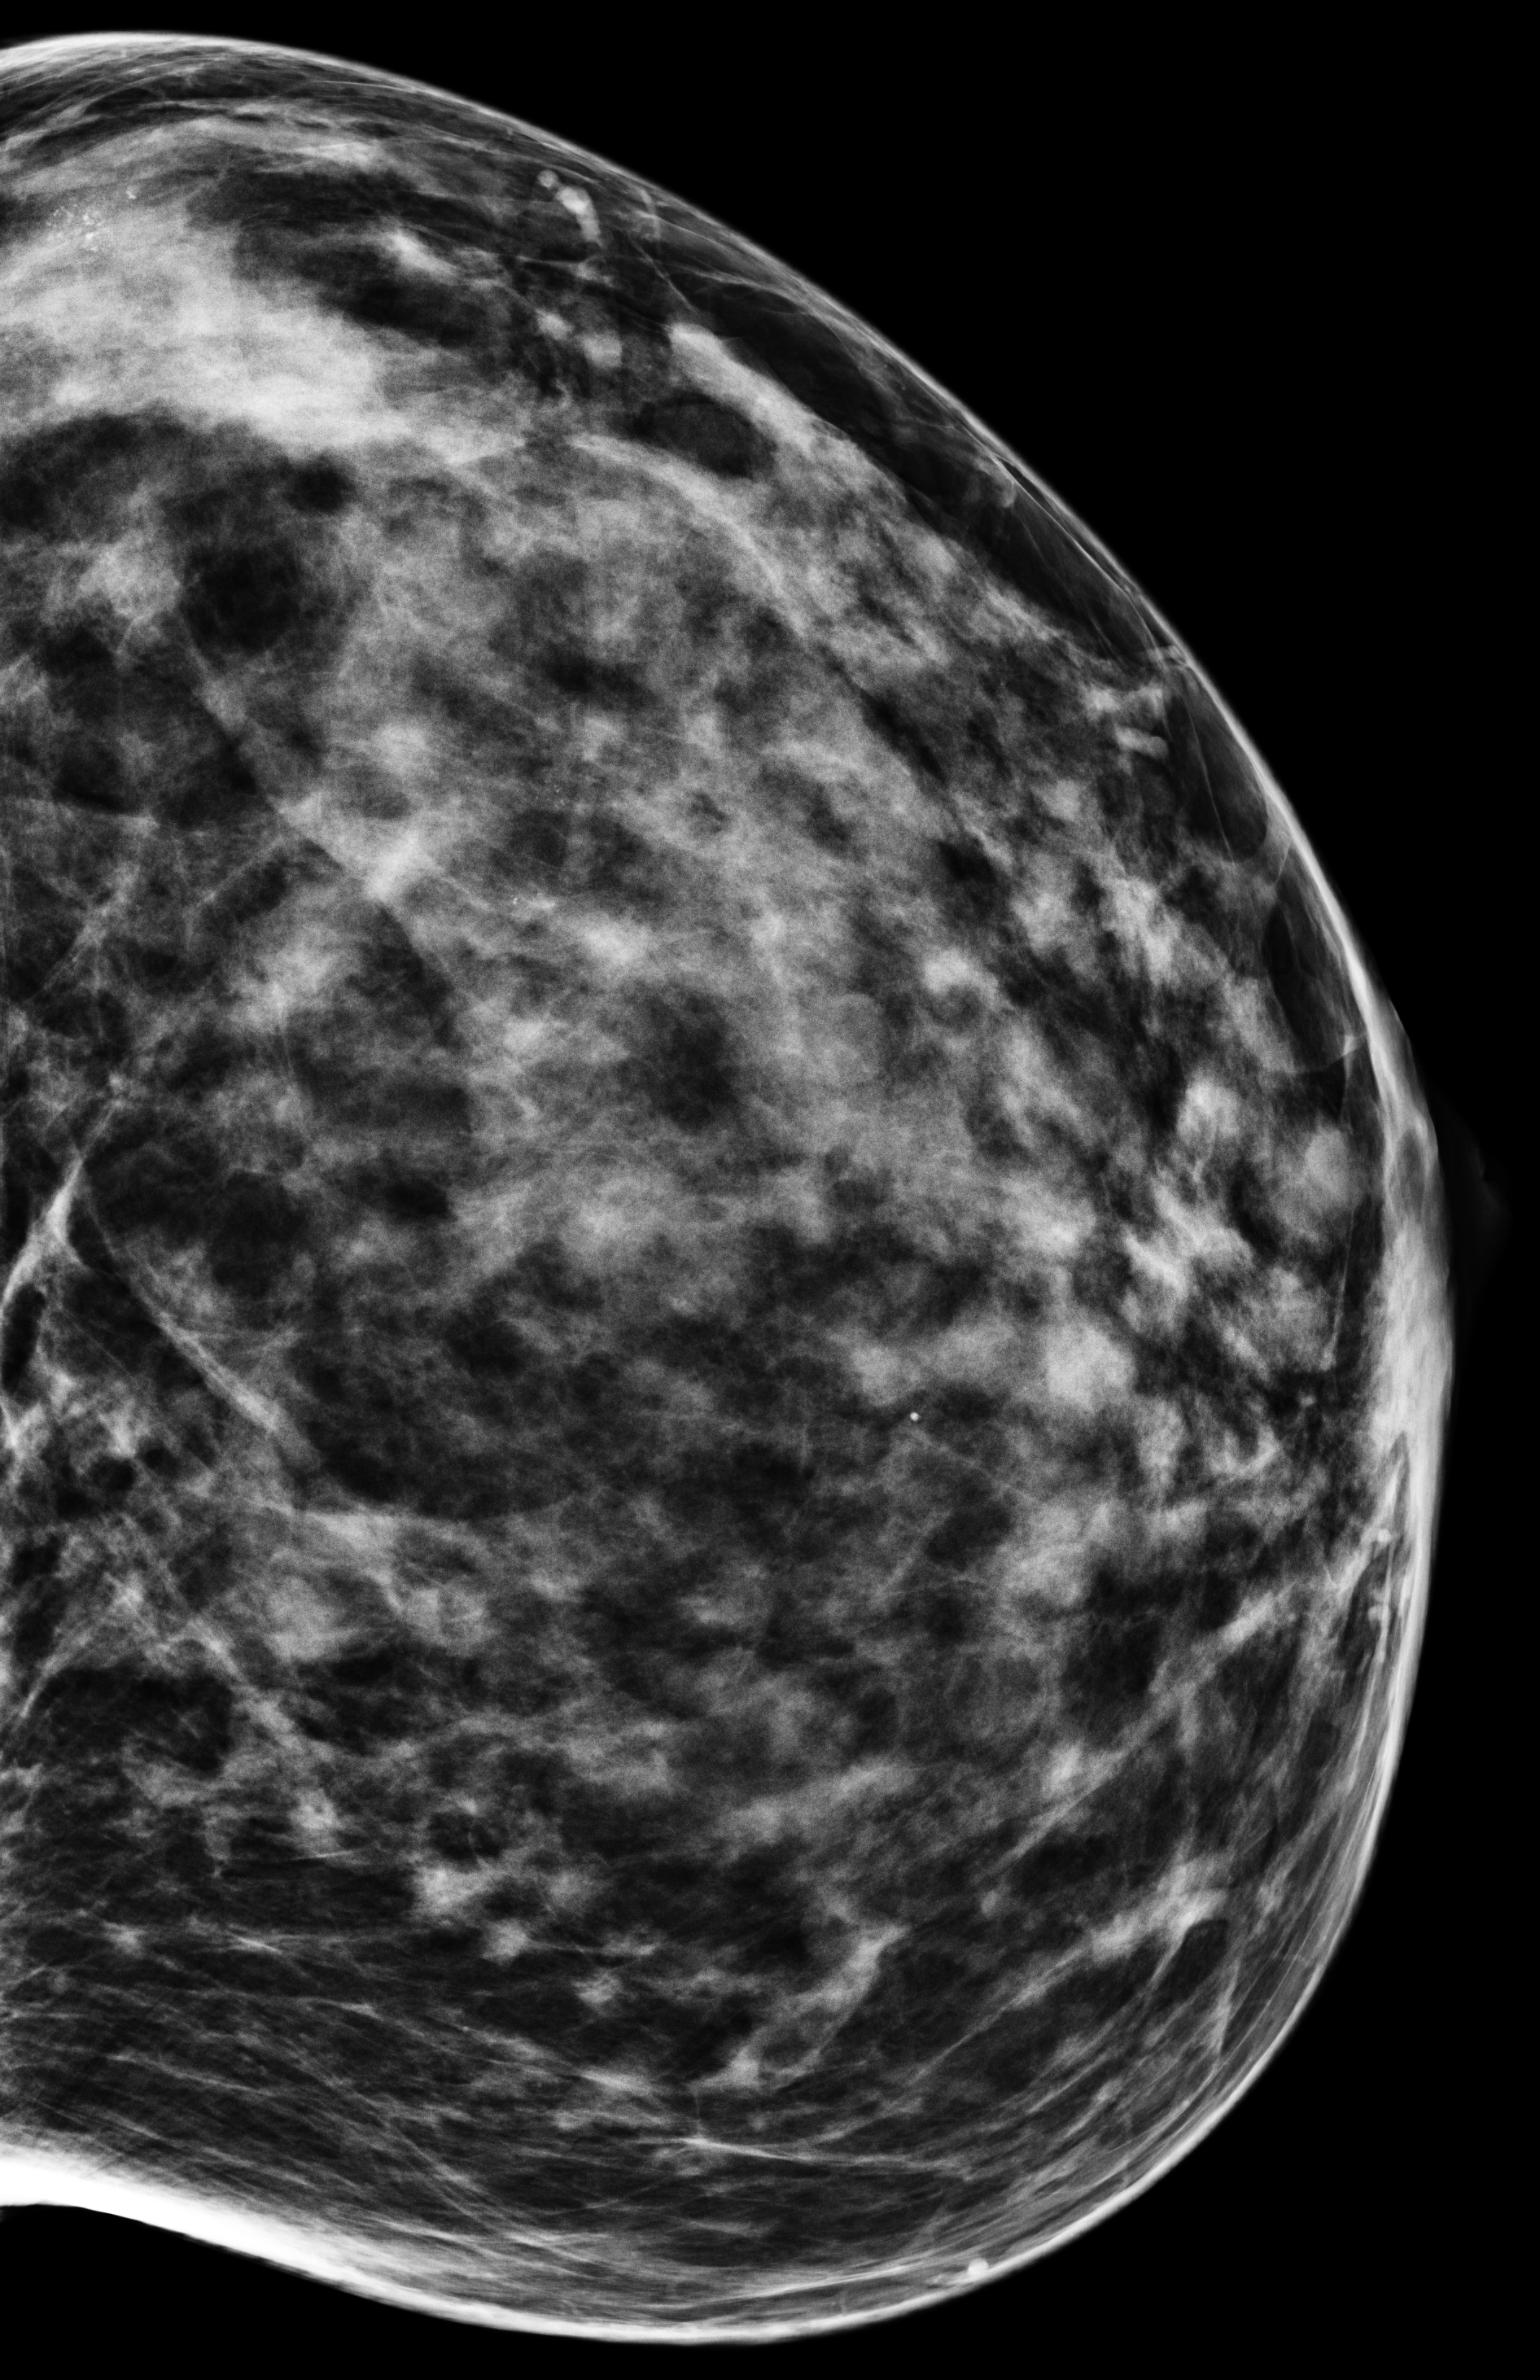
Left CC mammogram.
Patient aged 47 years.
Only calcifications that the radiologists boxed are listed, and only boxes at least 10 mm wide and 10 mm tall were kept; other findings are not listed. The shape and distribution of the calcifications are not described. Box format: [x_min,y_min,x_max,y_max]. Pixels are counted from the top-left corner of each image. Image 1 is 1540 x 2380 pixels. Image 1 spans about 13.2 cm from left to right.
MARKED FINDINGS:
Marked in image 1: microcalcifications, at [33,152,155,289].
The box measures about 11 x 12 mm (width x height).
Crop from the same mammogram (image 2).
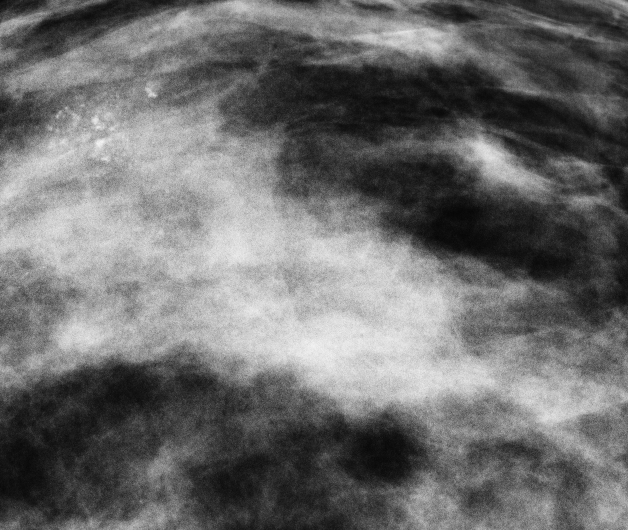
Within this crop (image 2) the box around the marked calcifications lies at [30,40,180,208].